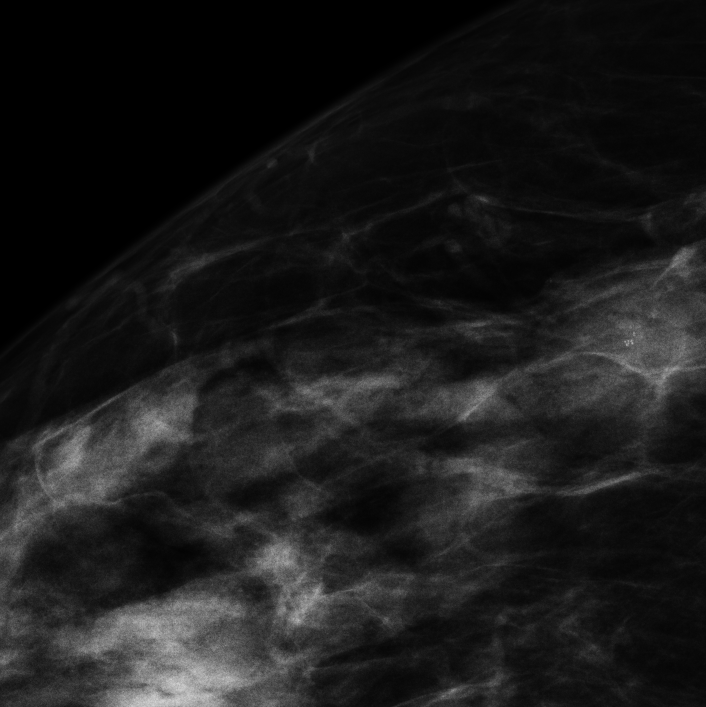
Part of a mammogram, cropped from the full view.
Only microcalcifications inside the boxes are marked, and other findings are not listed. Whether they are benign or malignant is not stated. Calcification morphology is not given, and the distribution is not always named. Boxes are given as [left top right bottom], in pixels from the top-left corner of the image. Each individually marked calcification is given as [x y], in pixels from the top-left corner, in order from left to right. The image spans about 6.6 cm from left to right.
Marked microcalcifications: [602 320 651 359]
Box size (width x height): about 5 x 4 mm
Number of individually marked calcifications: 3
Positions: [627 343]; [632 341]; [634 334]